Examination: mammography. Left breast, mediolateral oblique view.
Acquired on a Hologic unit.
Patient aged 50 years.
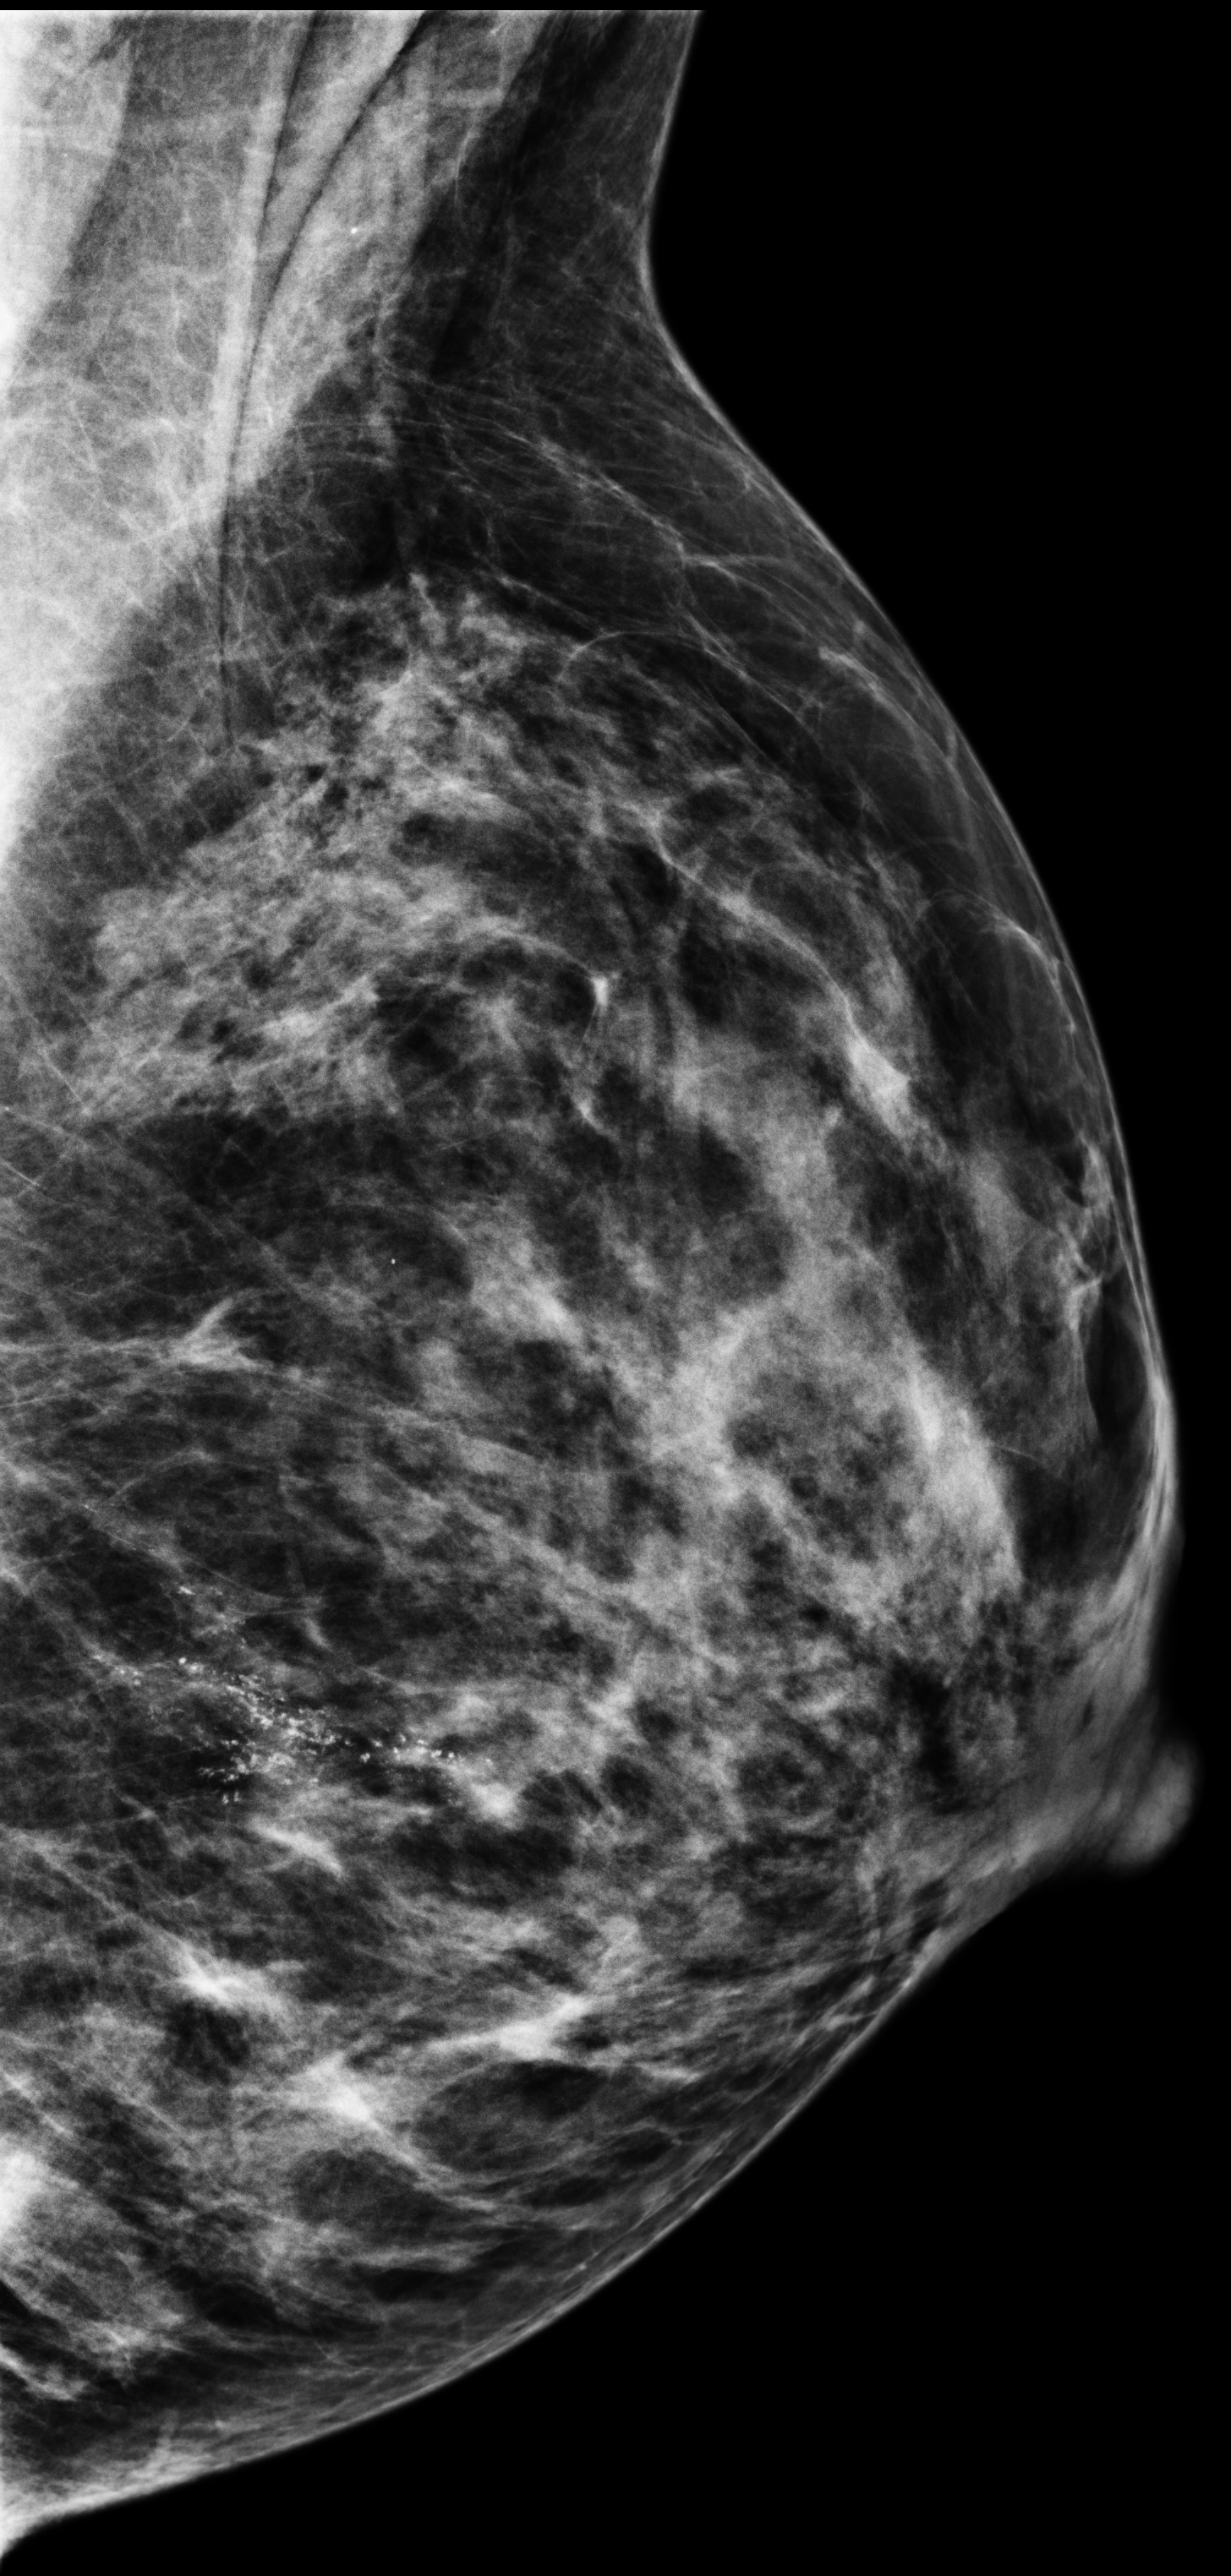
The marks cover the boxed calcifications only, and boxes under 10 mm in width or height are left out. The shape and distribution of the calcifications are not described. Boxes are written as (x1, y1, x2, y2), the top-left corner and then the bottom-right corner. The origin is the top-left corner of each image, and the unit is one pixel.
Marked in image 1: microcalcifications, at (38, 1521, 507, 1990).
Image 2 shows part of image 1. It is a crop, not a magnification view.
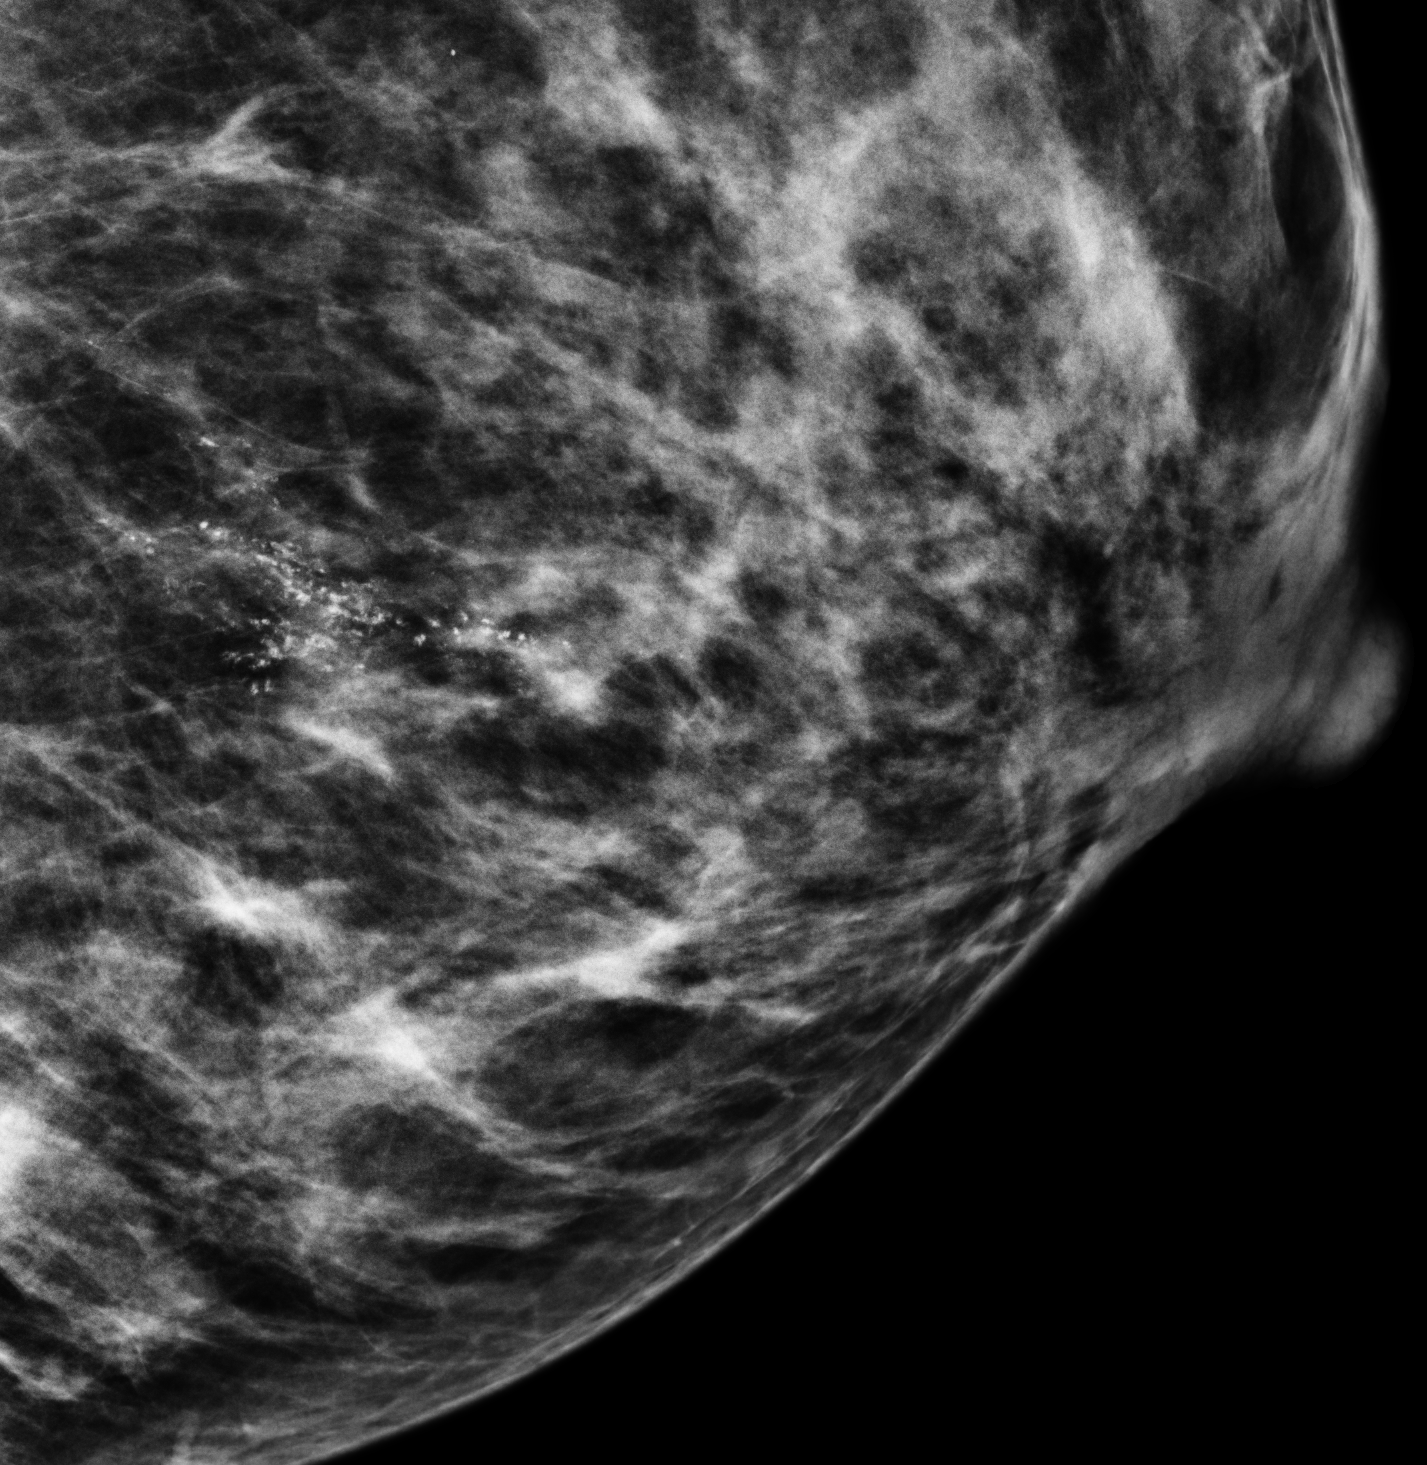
In image 2, the box around the marked calcifications lies at (33, 360, 588, 915).